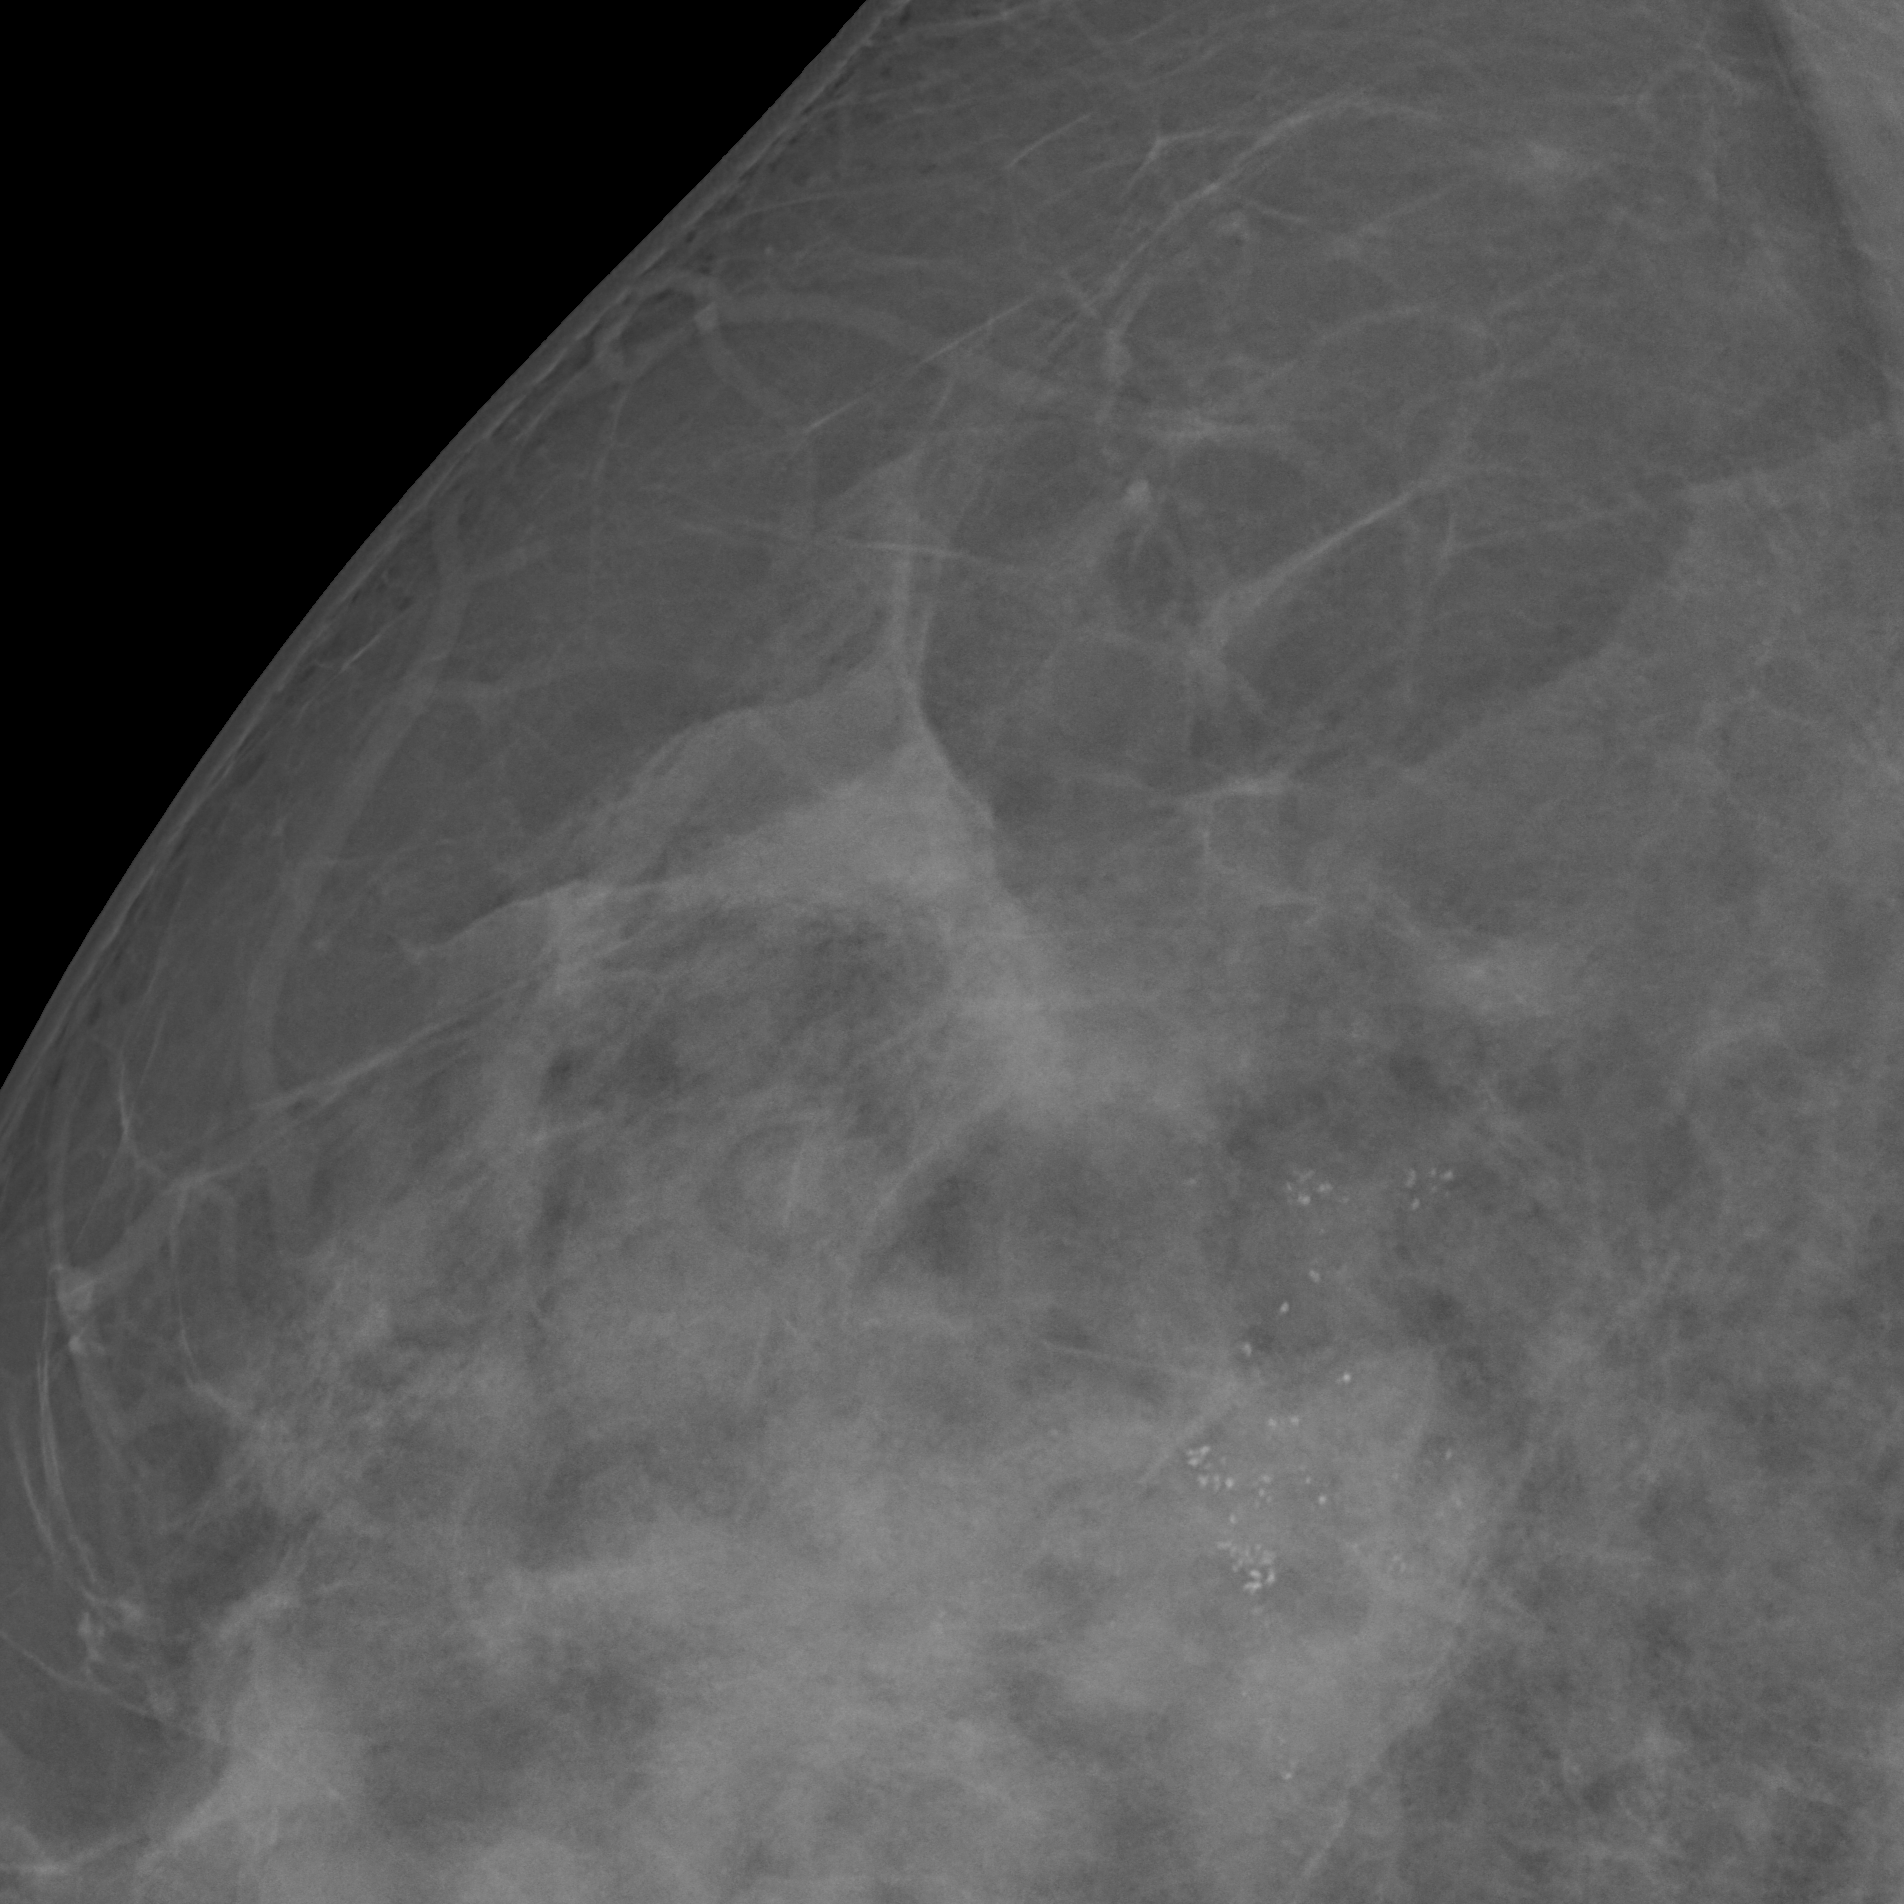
This image is cropped from a mammogram.
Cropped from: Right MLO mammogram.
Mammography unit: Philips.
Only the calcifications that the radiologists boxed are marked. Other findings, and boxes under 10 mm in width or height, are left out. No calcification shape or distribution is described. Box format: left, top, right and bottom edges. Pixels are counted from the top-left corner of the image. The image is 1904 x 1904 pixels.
Marked microcalcifications: (left=1198, top=1147, right=1503, bottom=1807)